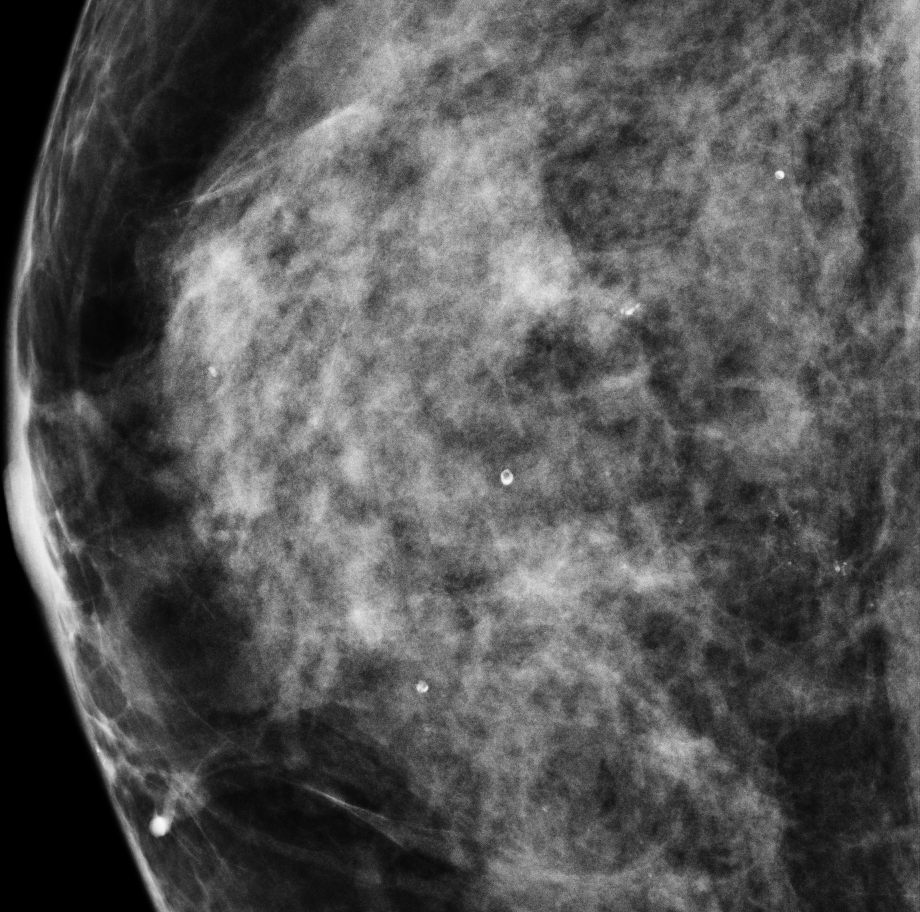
This image is cropped from a mammogram.
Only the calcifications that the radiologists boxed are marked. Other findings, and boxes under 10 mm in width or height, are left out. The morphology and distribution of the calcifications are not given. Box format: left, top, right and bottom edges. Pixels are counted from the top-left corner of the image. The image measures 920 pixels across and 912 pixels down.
Calcifications are marked (one box): {"left": 696, "top": 432, "right": 908, "bottom": 644}.